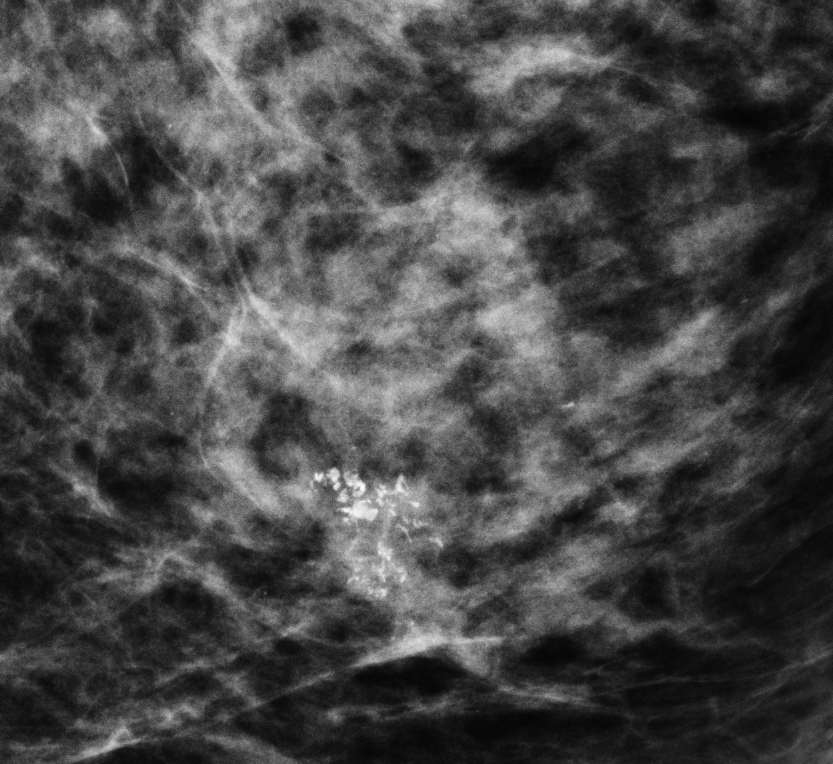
Close-up crop from a mammogram.
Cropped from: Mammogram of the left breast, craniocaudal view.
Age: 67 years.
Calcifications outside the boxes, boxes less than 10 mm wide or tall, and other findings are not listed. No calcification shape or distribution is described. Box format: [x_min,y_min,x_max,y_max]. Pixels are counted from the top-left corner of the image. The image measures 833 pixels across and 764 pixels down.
In the image, one box marks microcalcifications, at [291,448,461,641].